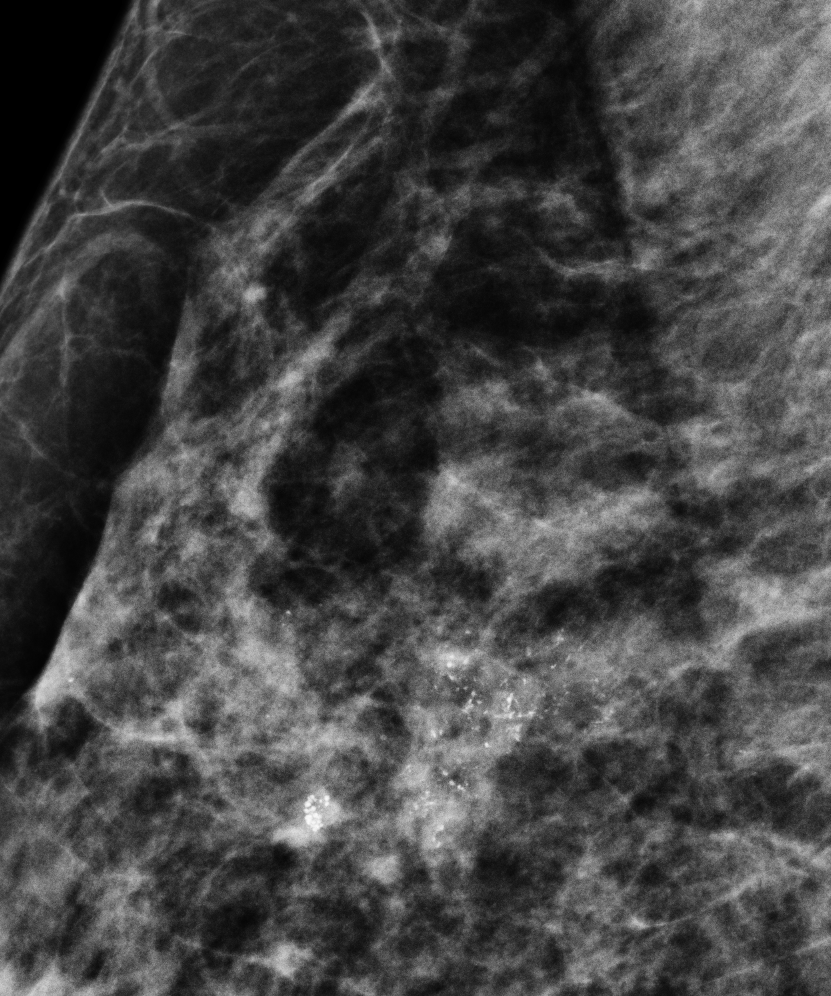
This image is cropped from a mammogram.
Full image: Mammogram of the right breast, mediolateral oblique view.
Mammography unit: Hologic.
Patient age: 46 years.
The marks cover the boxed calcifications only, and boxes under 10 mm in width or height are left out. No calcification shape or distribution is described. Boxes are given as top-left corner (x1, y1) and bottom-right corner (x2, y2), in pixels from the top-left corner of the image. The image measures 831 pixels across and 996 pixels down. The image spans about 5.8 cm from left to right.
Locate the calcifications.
Microcalcifications are marked (one box): (x1=298, y1=609, x2=637, y2=847).
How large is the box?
The box measures about 24 x 17 mm (width x height).